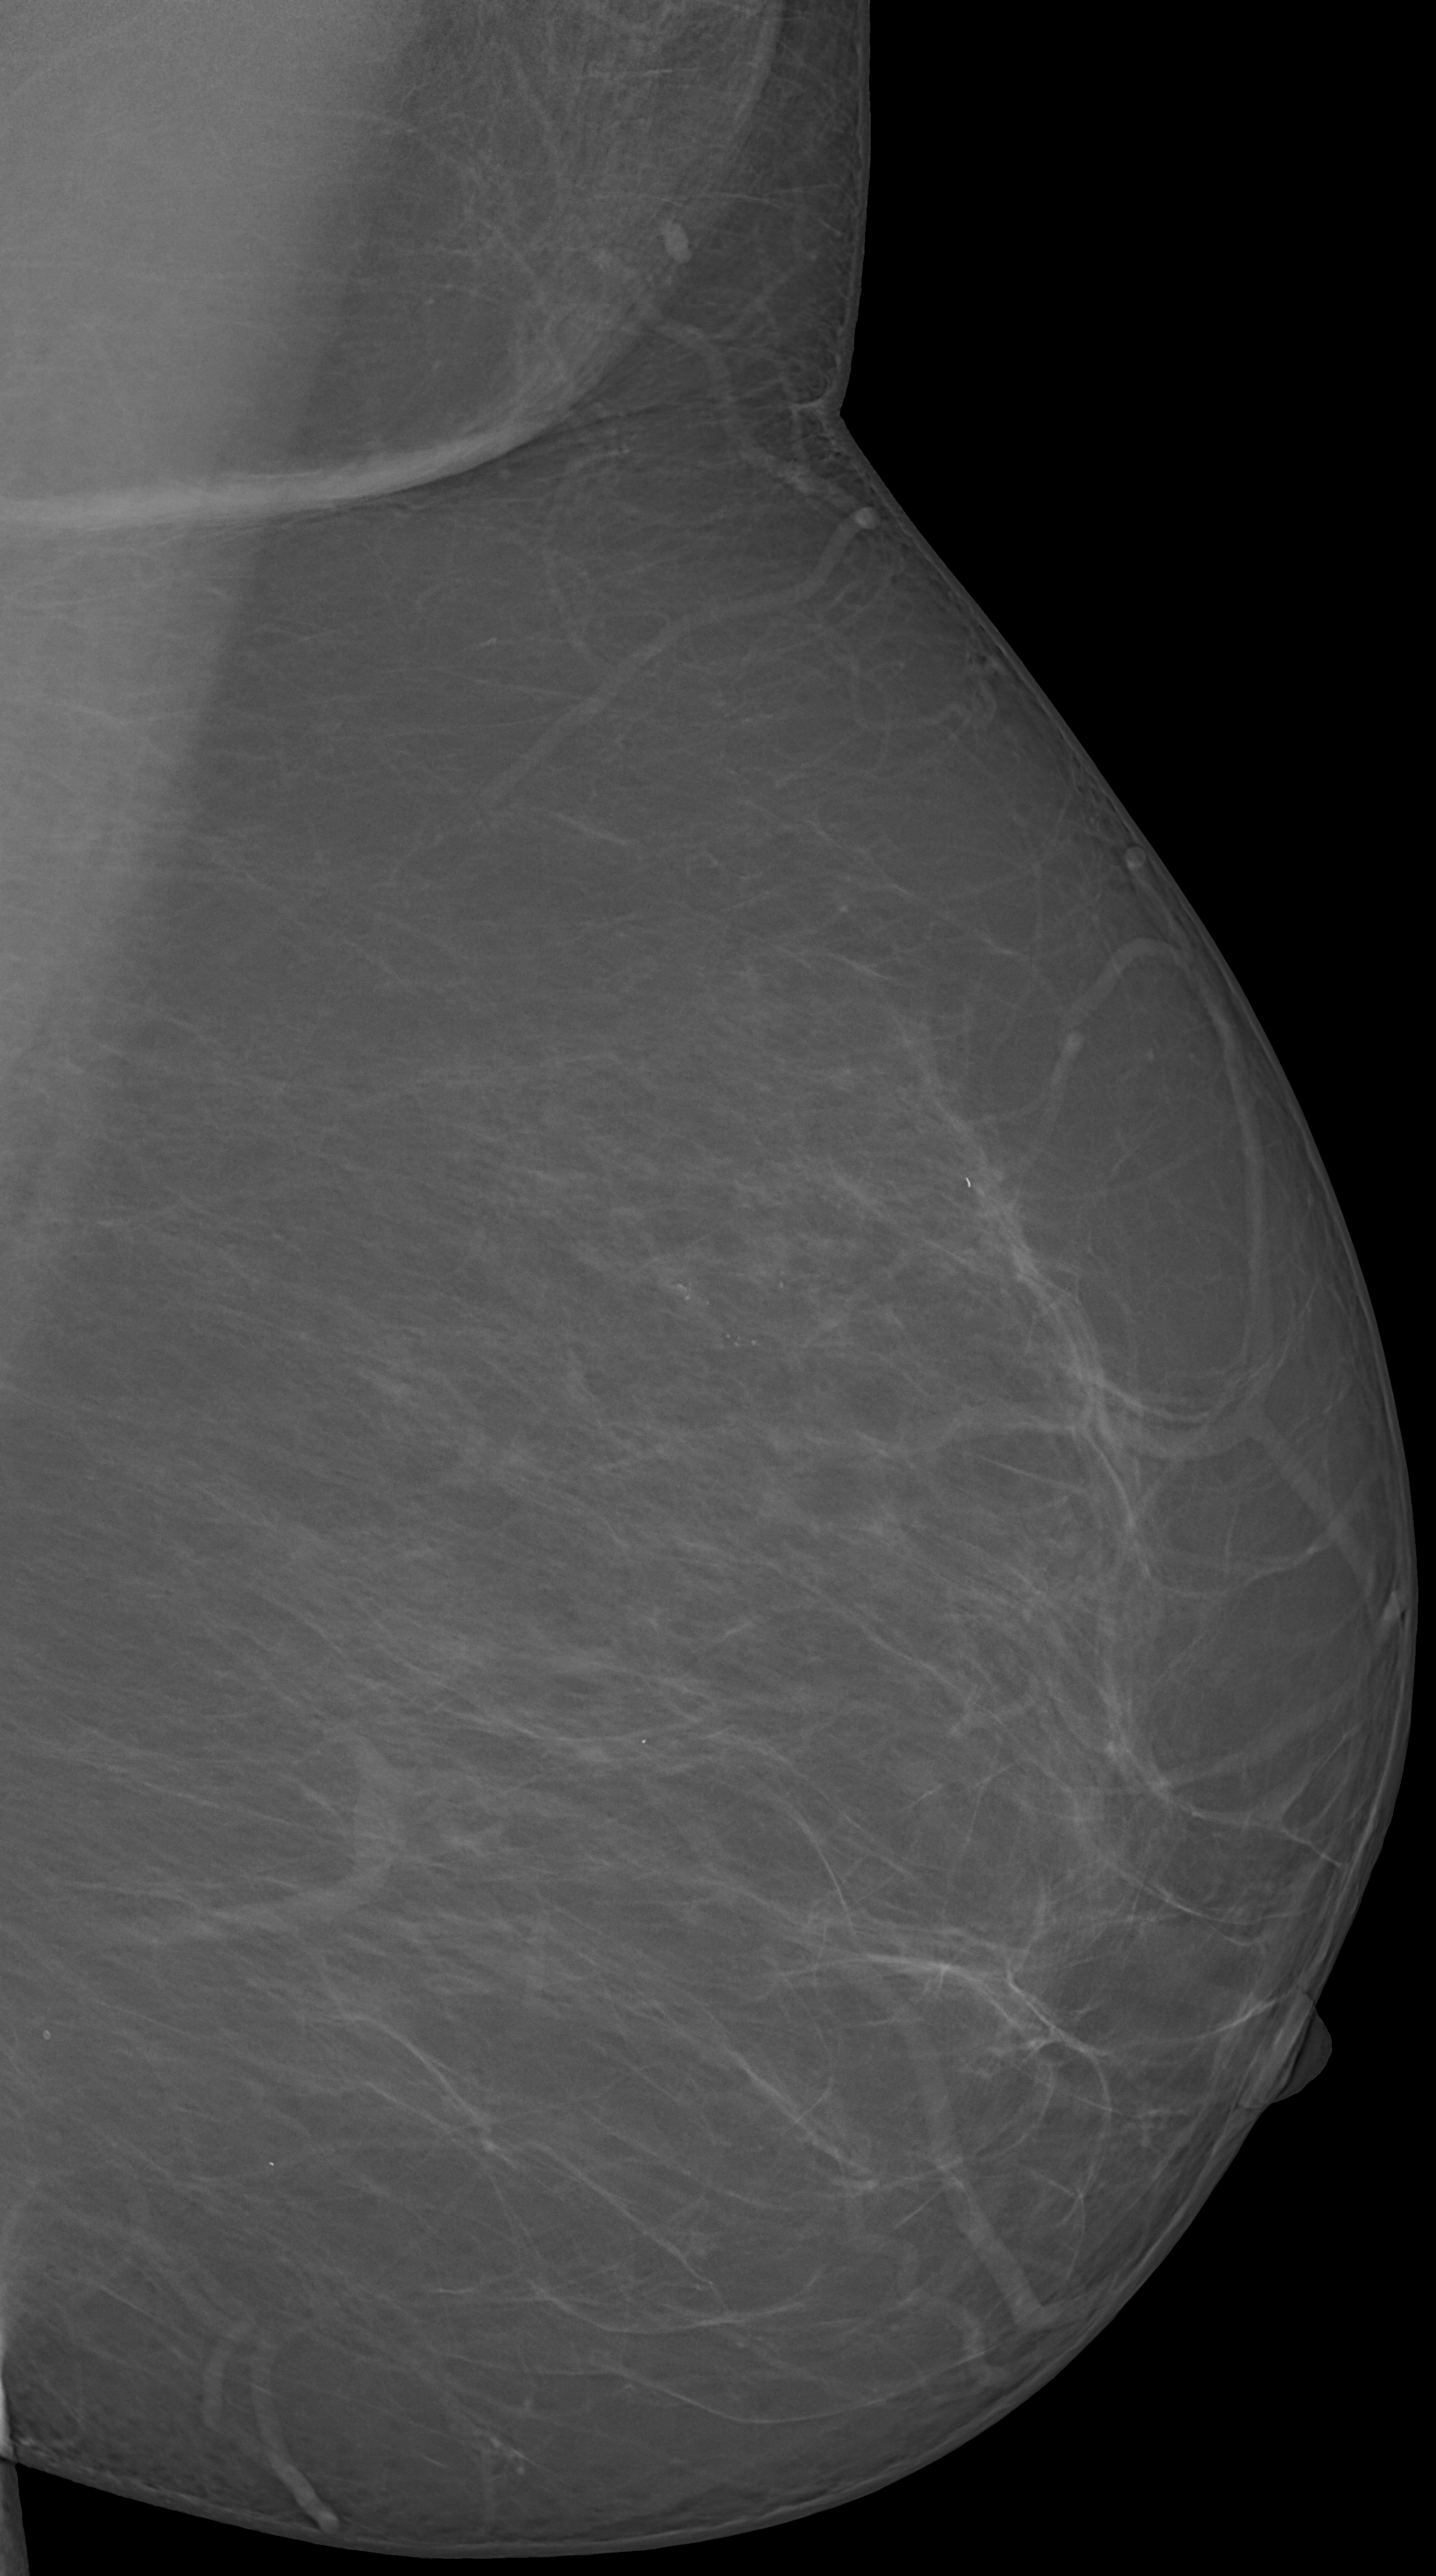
This is the mediolateral oblique view of the left breast.
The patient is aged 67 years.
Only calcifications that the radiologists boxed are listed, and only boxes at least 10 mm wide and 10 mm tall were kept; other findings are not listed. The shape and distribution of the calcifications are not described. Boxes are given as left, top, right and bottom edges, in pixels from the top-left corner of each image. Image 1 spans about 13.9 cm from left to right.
Marked calcifications in image 1: (left=644, top=1255, right=795, bottom=1367)
Box size (width x height): about 15 x 11 mm
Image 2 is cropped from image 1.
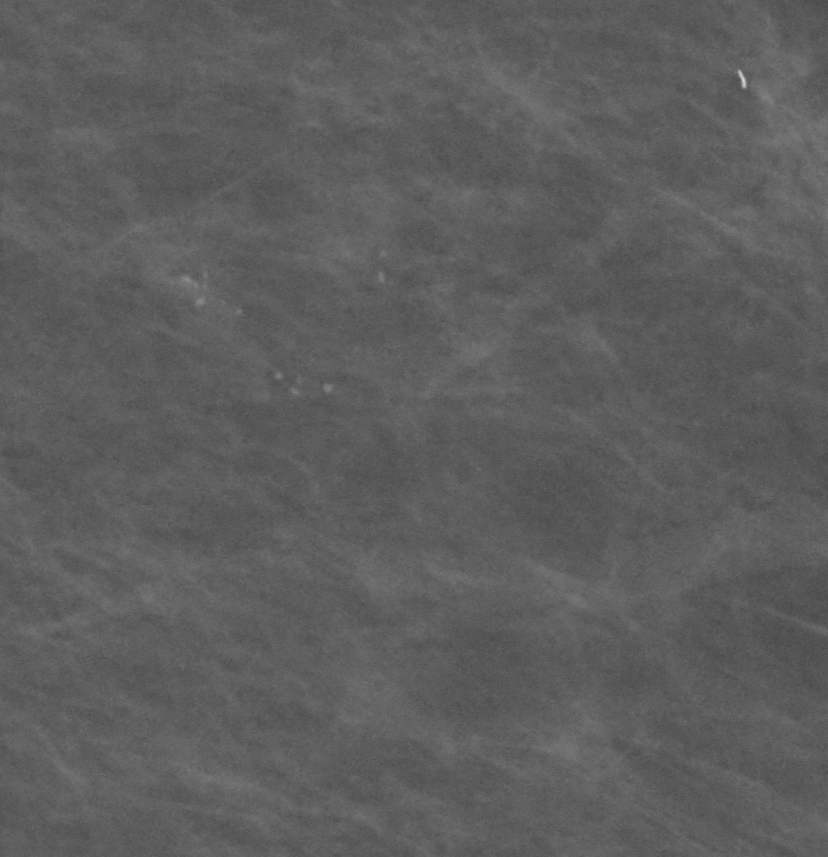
Marked calcifications in image 2: (left=116, top=219, right=407, bottom=435)